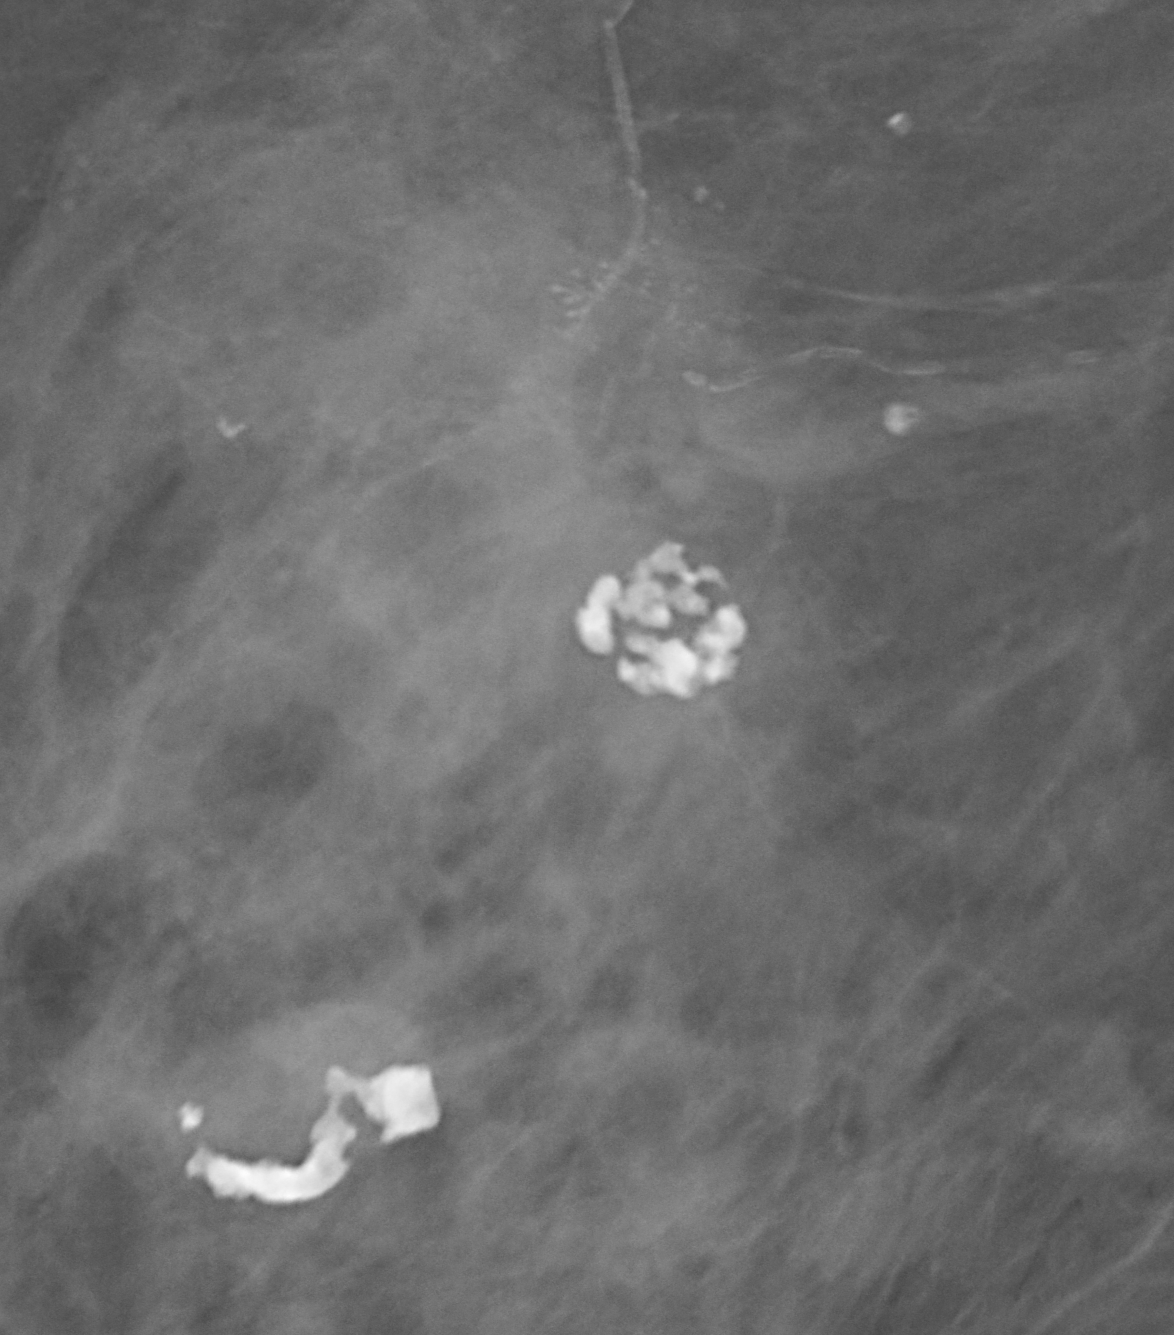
Close-up crop from a mammogram.
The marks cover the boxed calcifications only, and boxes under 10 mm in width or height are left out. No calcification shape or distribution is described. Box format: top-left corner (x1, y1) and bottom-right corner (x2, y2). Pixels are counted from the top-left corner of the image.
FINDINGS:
The radiologists marked microcalcifications: {"x1": 526, "y1": 164, "x2": 759, "y2": 428}.